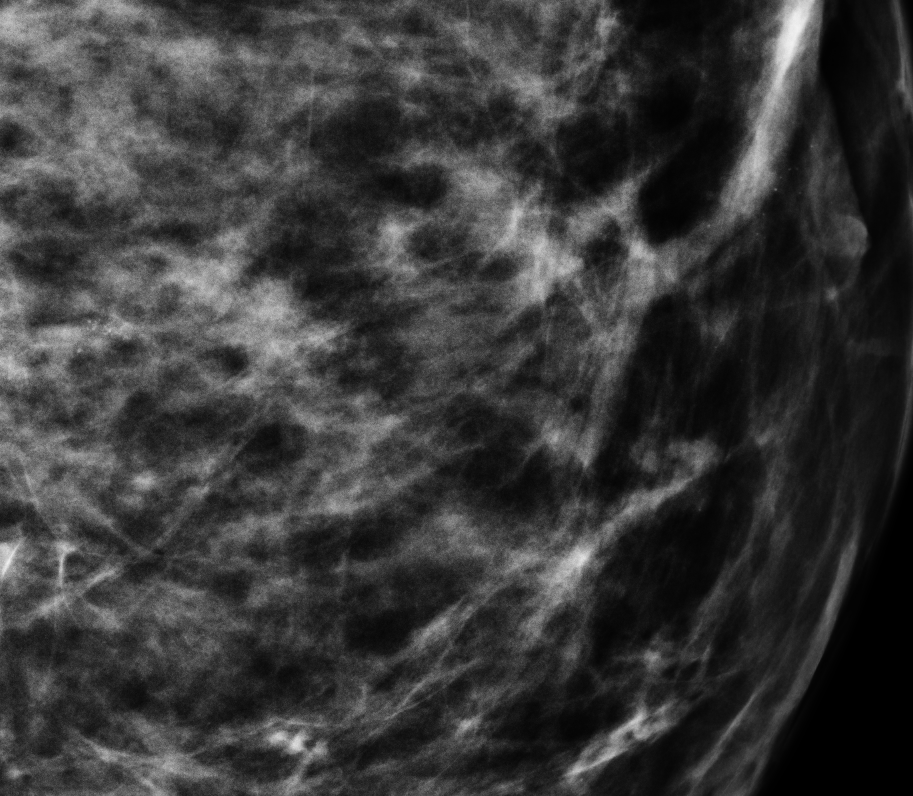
Close-up crop from a mammogram.
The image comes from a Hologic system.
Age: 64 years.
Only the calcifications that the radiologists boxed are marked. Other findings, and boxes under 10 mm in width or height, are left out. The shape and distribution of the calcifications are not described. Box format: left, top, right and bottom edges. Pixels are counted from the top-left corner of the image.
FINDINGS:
Microcalcifications are marked (one box): (left=44, top=271, right=190, bottom=421).